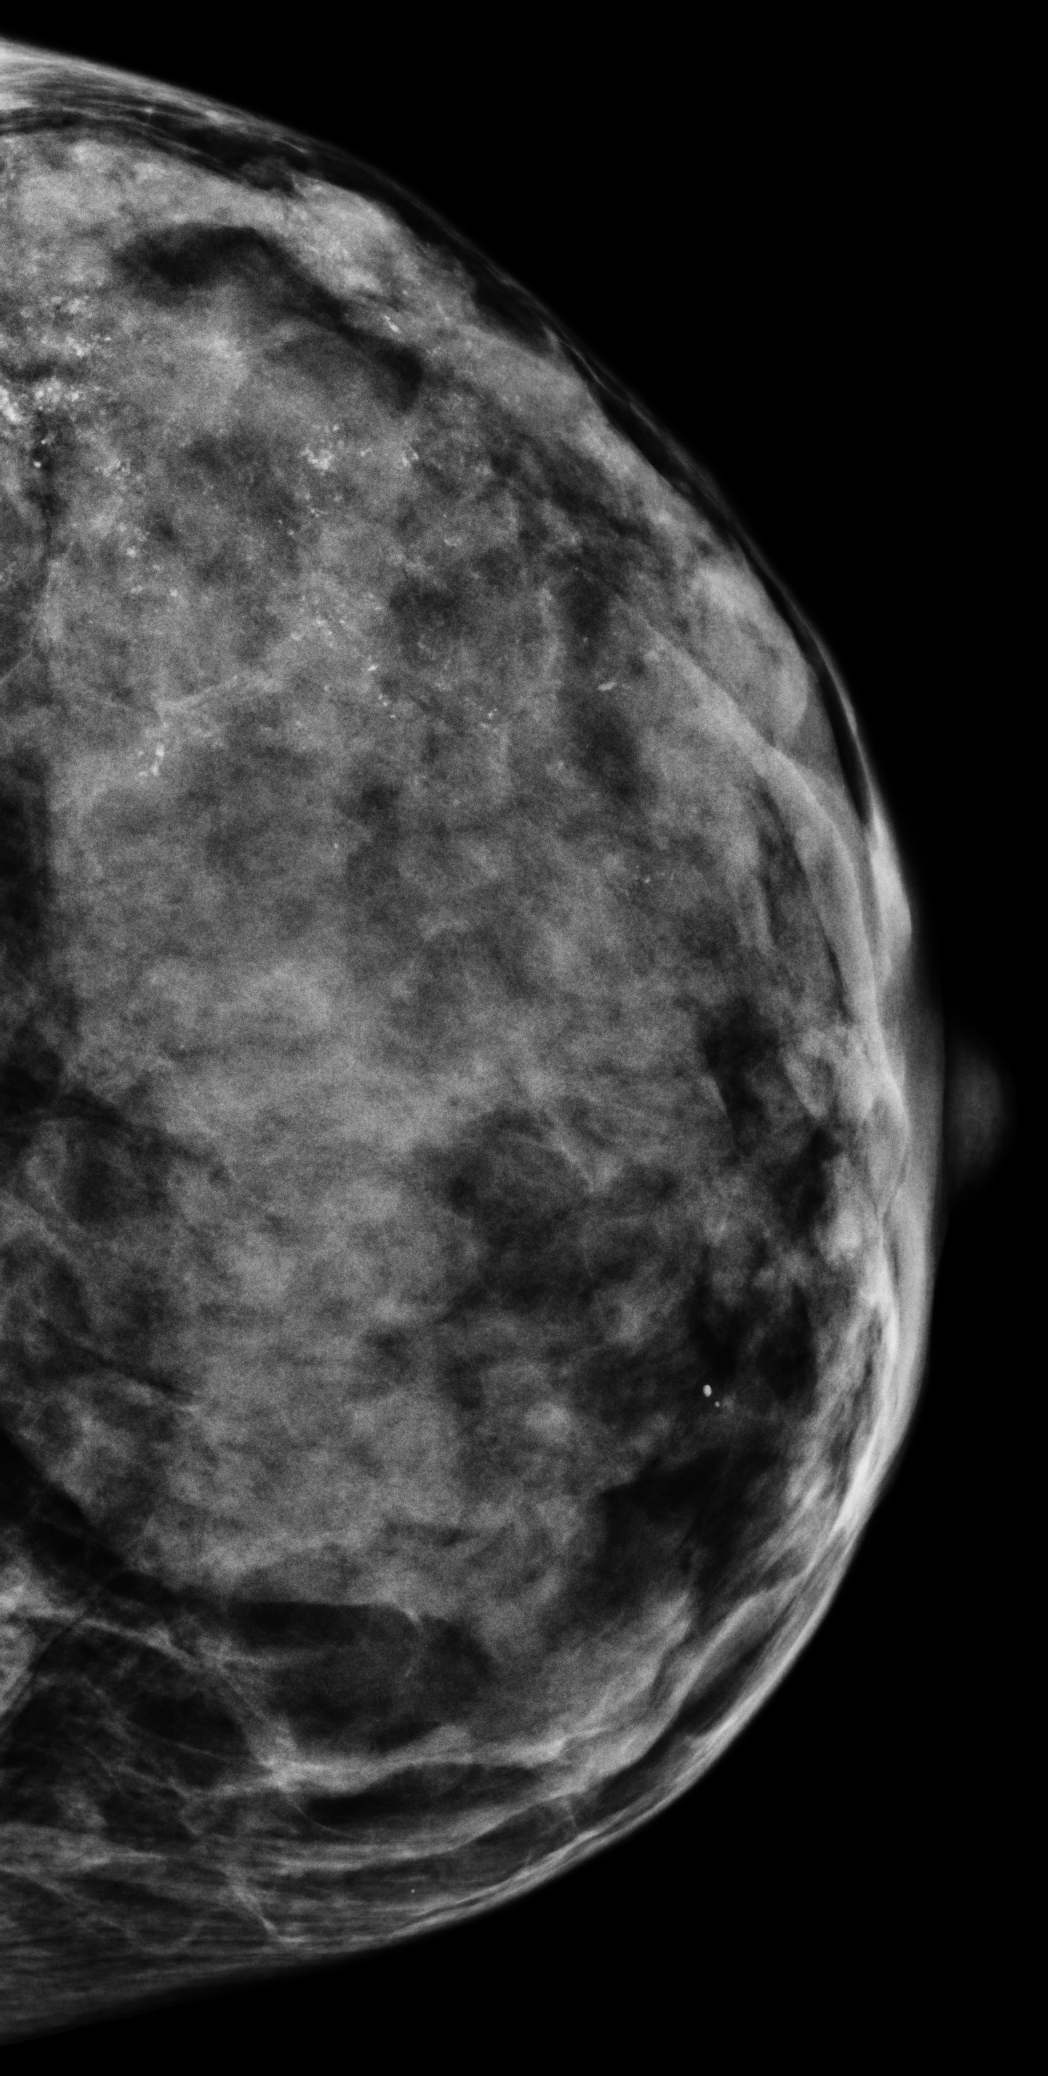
Digital mammography, left breast, CC projection.
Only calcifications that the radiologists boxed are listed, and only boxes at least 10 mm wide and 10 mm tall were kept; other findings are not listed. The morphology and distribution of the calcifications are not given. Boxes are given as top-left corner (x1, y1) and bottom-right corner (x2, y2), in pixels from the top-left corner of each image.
{"image": 1, "finding": "microcalcifications", "boxes": [{"x1": 0, "y1": 250, "x2": 167, "y2": 526}, {"x1": 422, "y1": 594, "x2": 645, "y2": 768}]}
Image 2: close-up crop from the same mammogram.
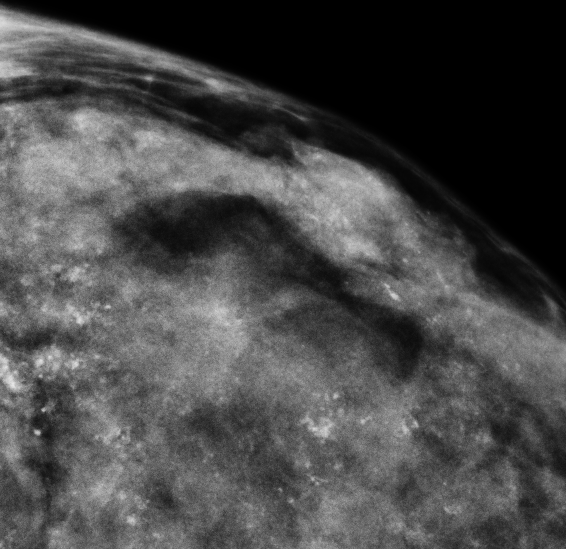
{"image": 2, "finding": "microcalcifications", "boxes": [{"x1": 0, "y1": 218, "x2": 167, "y2": 494}]}
{"image": 2, "shows_boxes_of_image_1": "first"}
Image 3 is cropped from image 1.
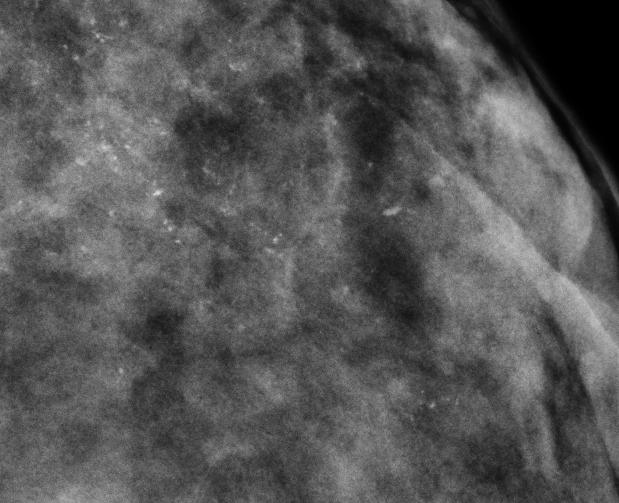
{"image": 3, "finding": "microcalcifications", "boxes": [{"x1": 207, "y1": 119, "x2": 430, "y2": 293}]}
{"image": 3, "shows_boxes_of_image_1": "second"}